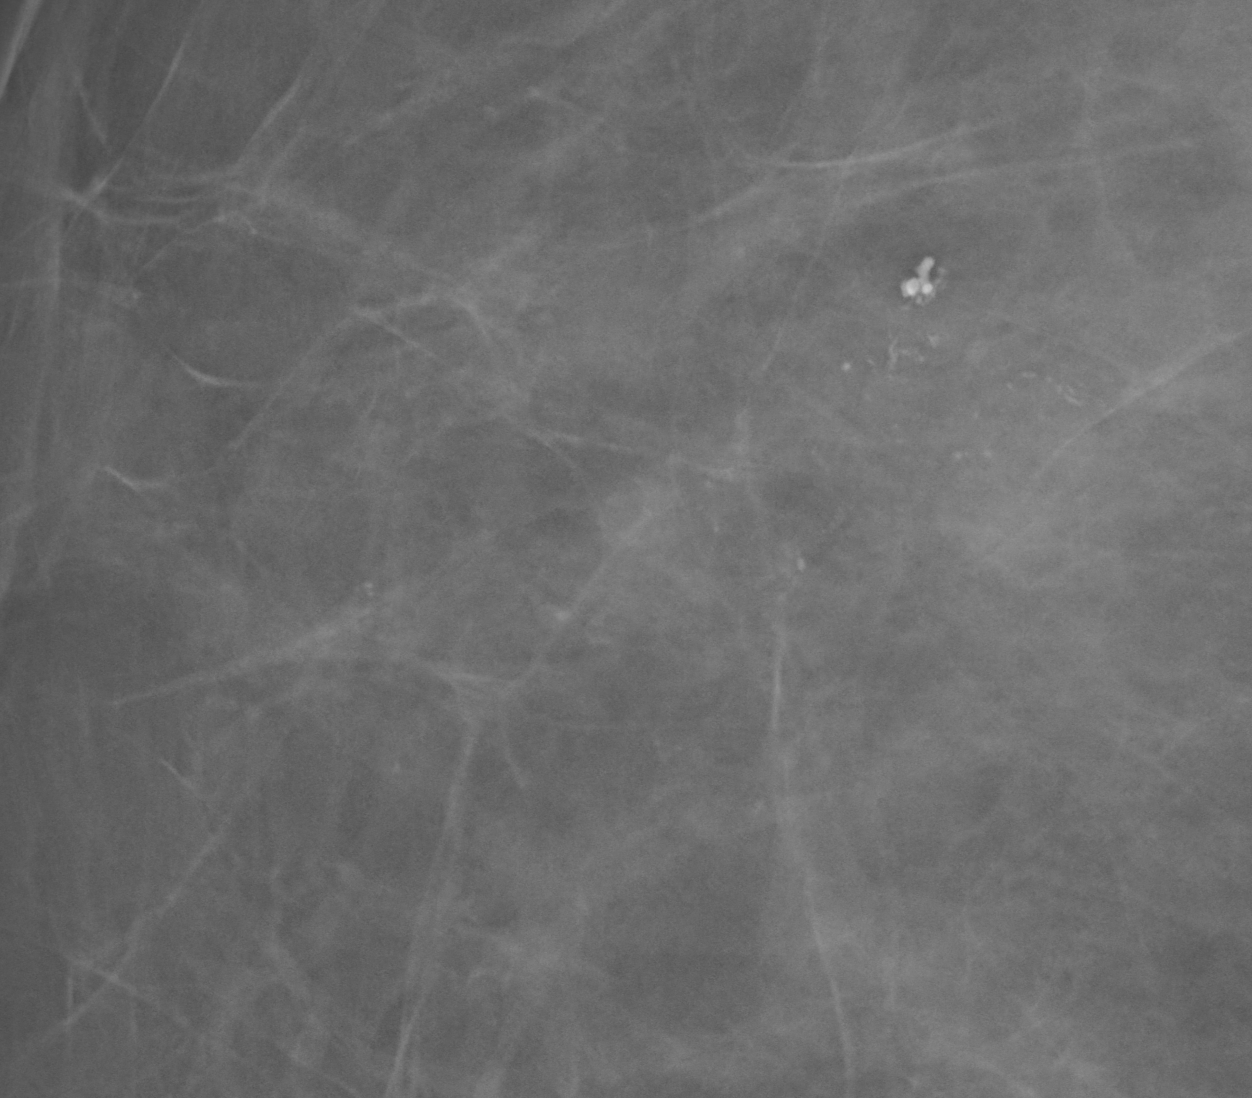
Cropped detail of a digital mammogram.
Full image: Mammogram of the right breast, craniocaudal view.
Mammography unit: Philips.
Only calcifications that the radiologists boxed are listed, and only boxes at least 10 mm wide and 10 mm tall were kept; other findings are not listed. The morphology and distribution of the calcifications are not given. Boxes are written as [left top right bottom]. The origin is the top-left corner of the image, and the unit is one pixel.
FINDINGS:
Calcifications are marked (one box): [794 253 1106 509].